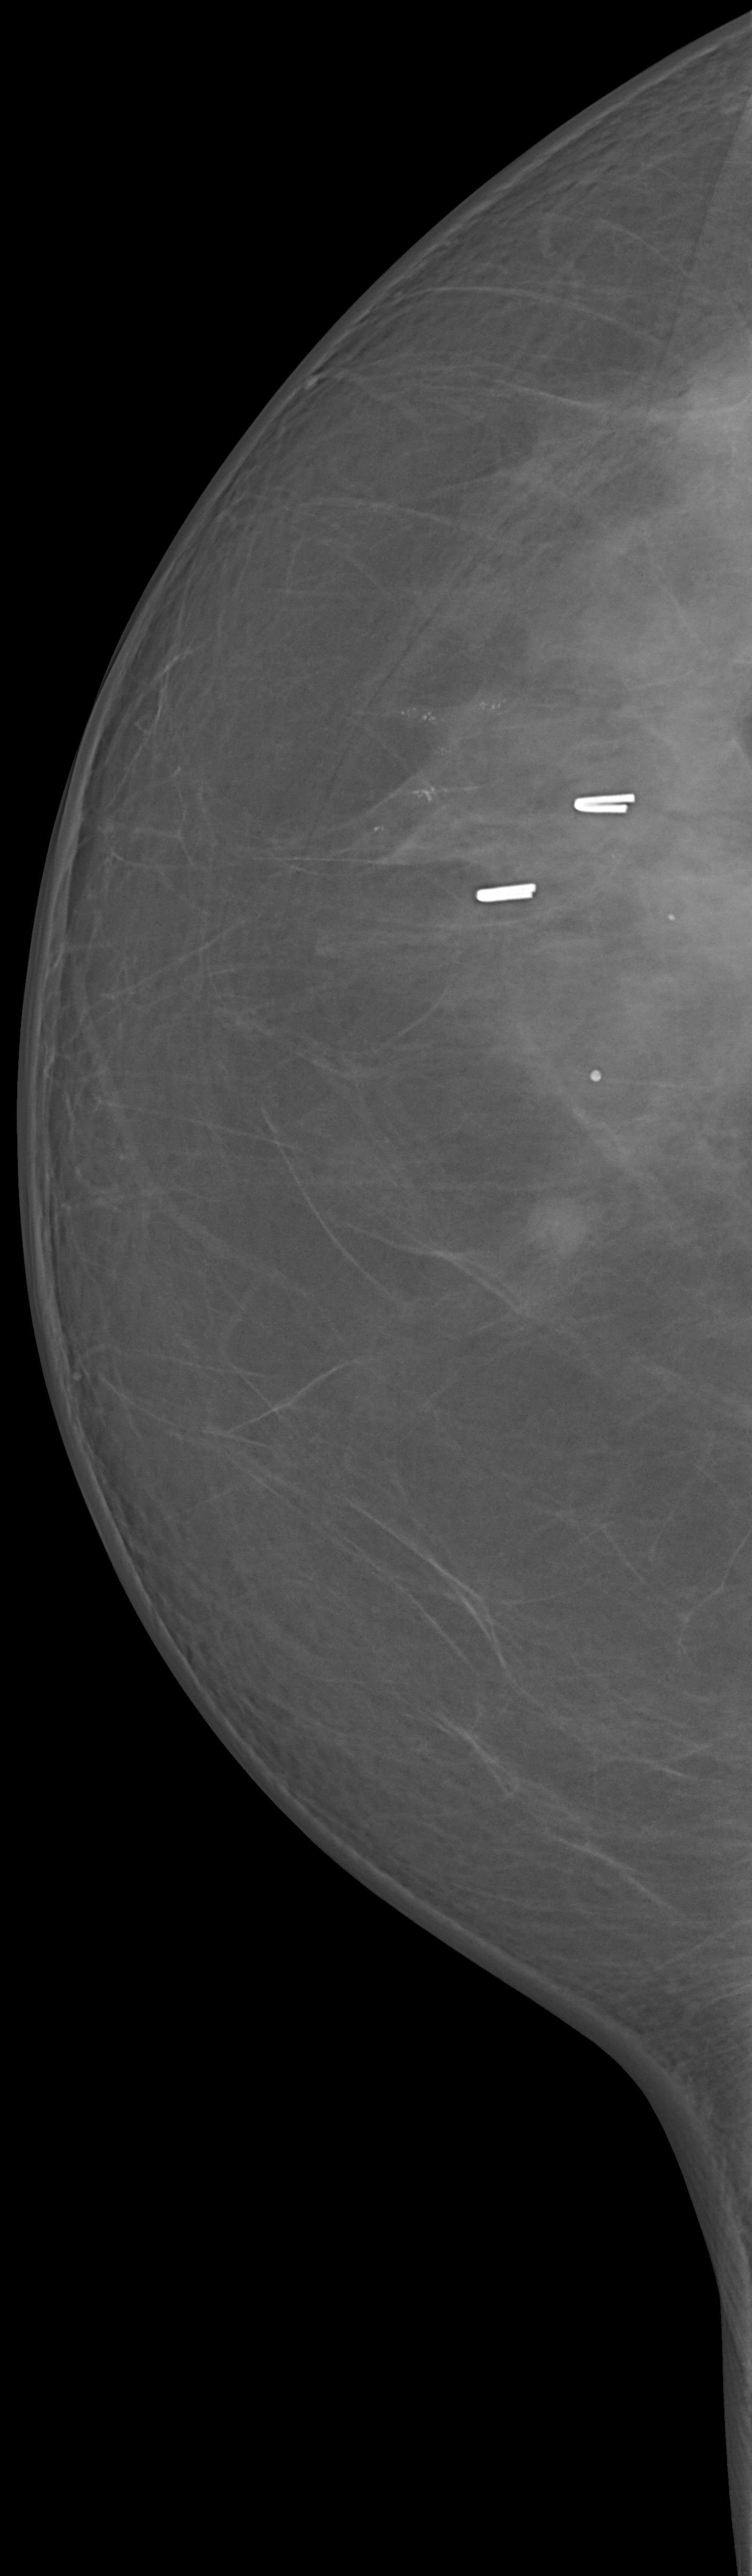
Craniocaudal view, right breast, digital mammogram.
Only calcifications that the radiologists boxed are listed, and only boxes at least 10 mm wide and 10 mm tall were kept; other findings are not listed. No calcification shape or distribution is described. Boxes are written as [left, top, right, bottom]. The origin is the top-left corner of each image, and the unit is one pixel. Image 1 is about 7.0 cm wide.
Calcifications are marked in image 1 (one box): [353, 684, 518, 847].
Size of the box: about 15 x 15 mm (width x height).
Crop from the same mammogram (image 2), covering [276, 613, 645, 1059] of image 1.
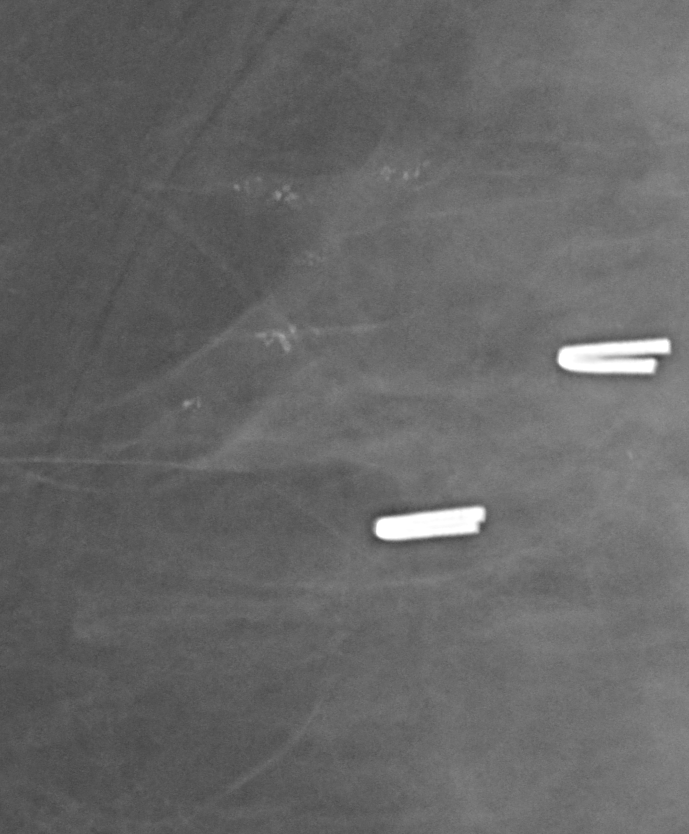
The radiologists marked calcifications in image 2: [144, 132, 453, 437].